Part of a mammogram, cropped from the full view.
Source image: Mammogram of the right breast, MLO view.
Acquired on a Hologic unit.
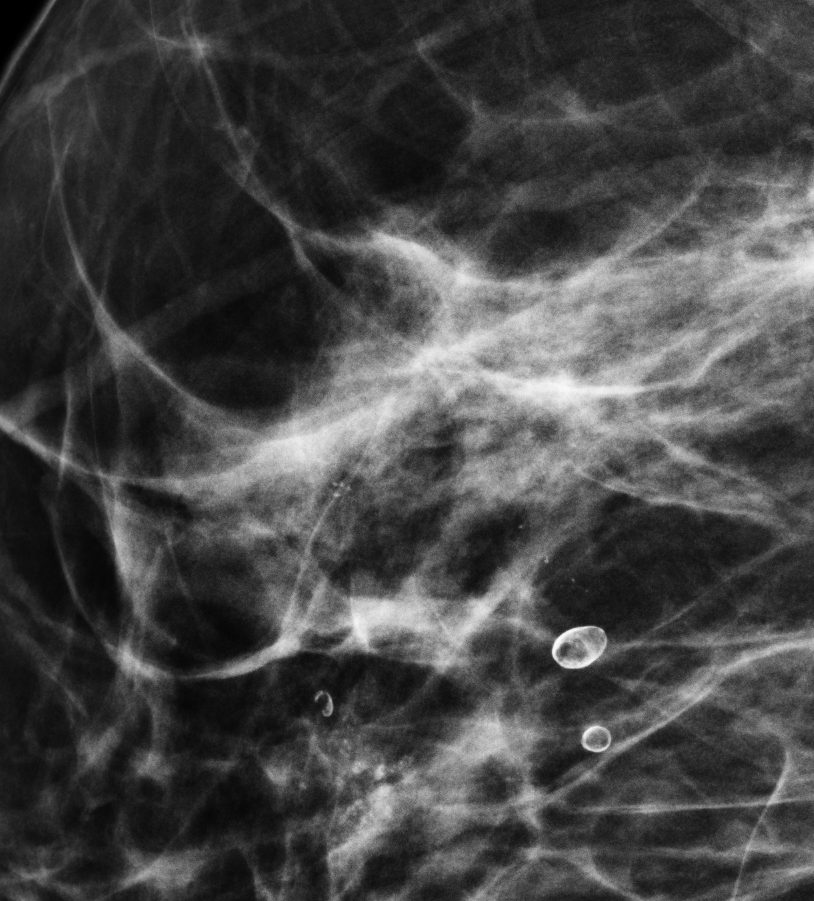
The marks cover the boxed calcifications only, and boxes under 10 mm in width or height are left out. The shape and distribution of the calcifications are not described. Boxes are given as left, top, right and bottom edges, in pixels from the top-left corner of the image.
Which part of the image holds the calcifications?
Marked: calcifications, at {"left": 247, "top": 704, "right": 431, "bottom": 856}.